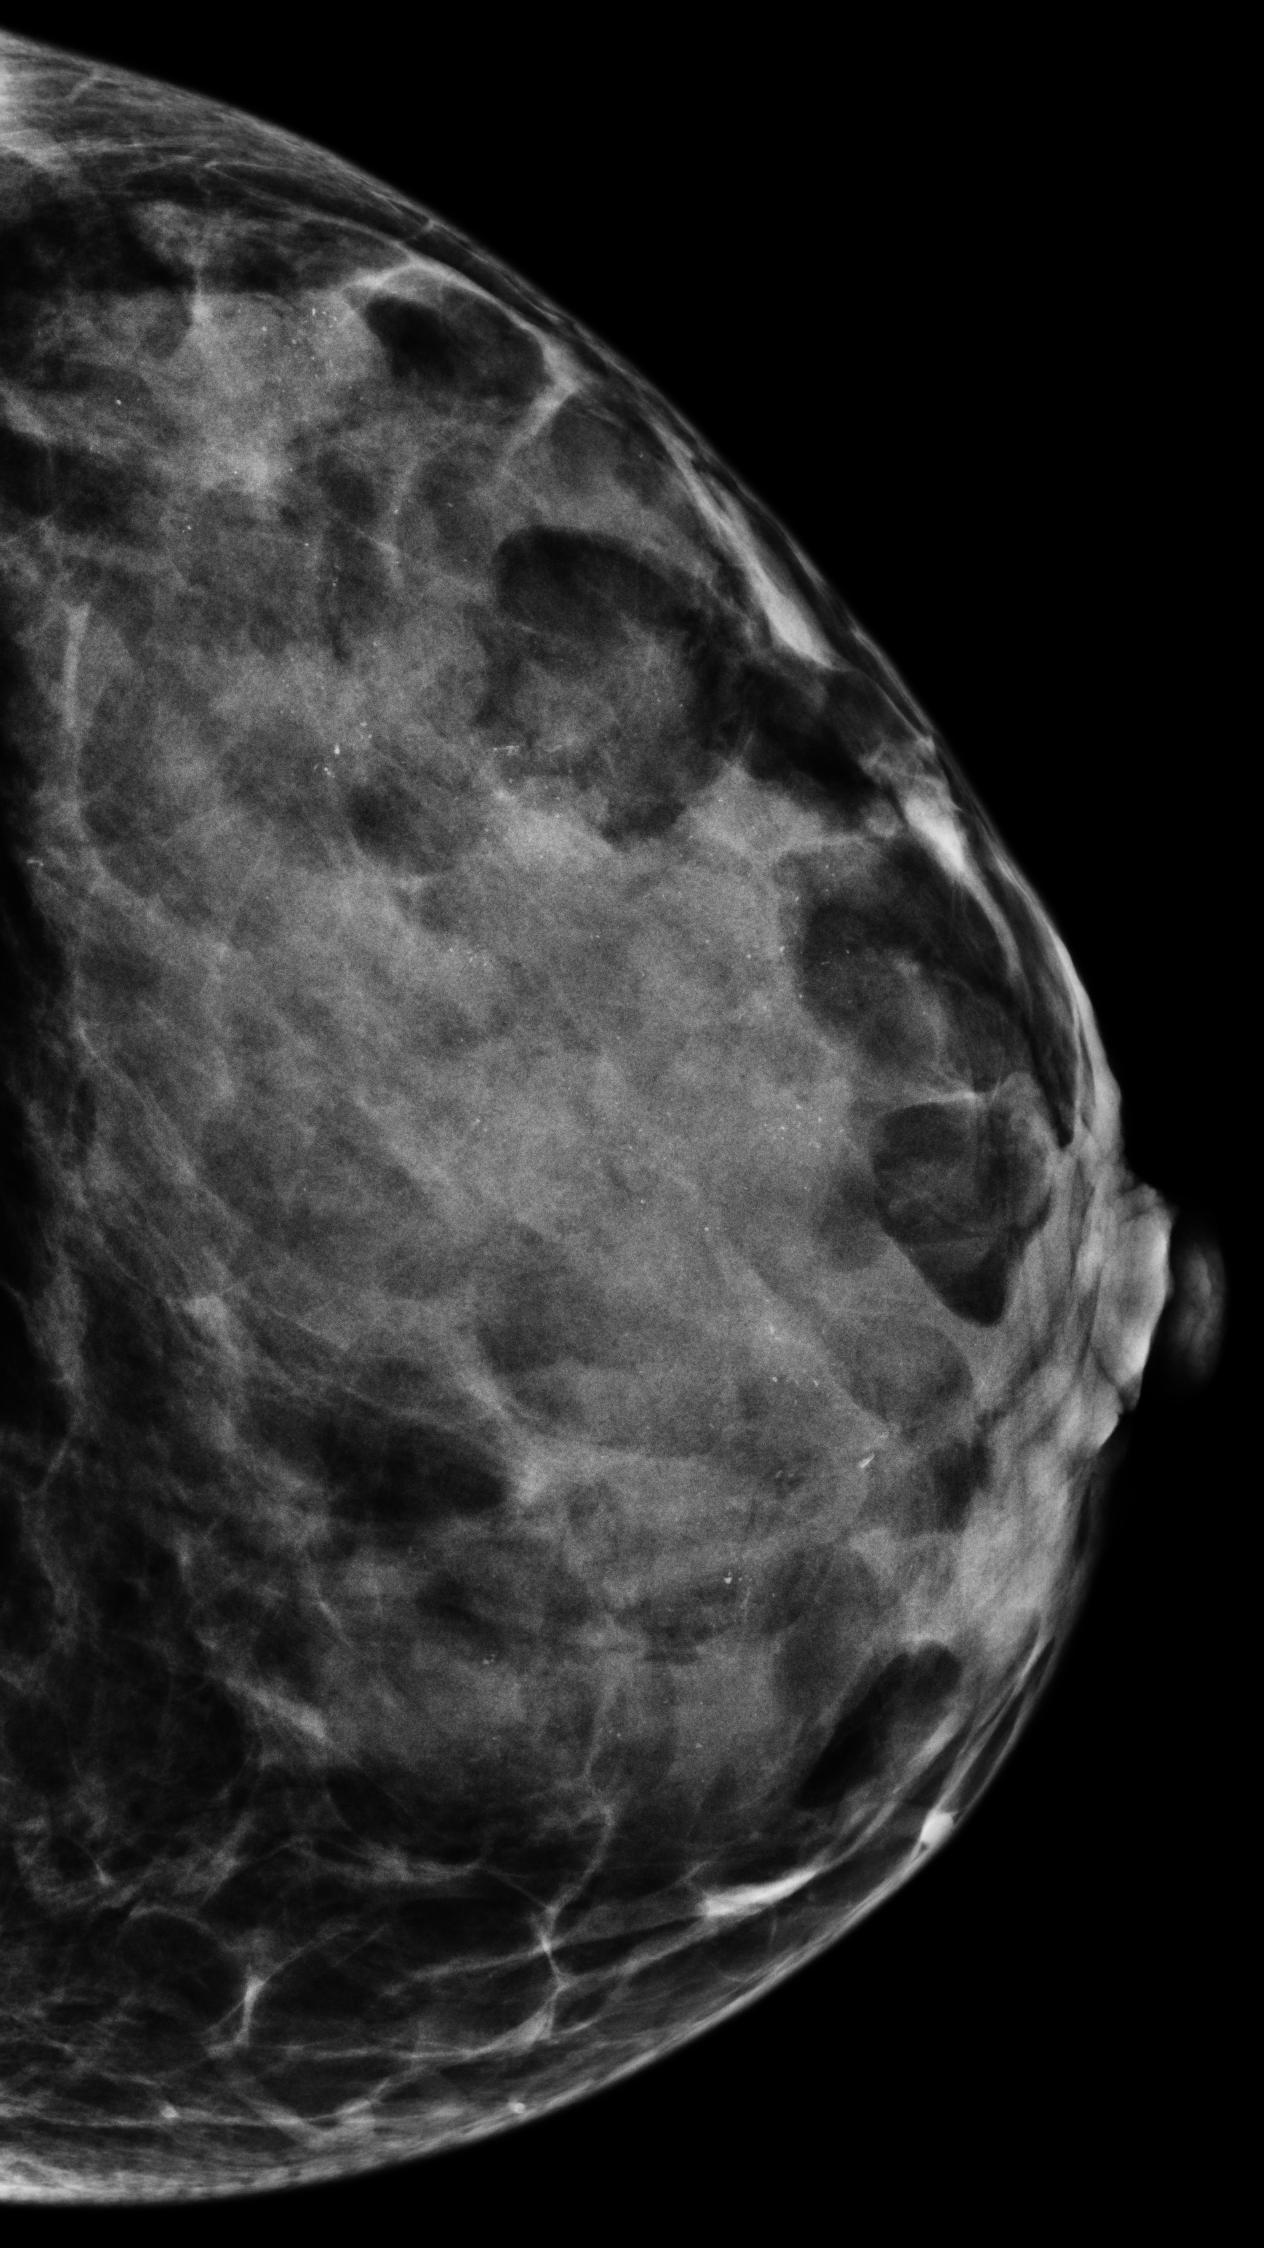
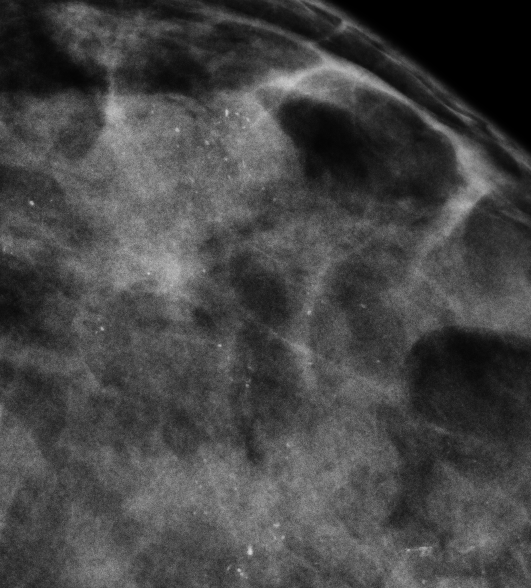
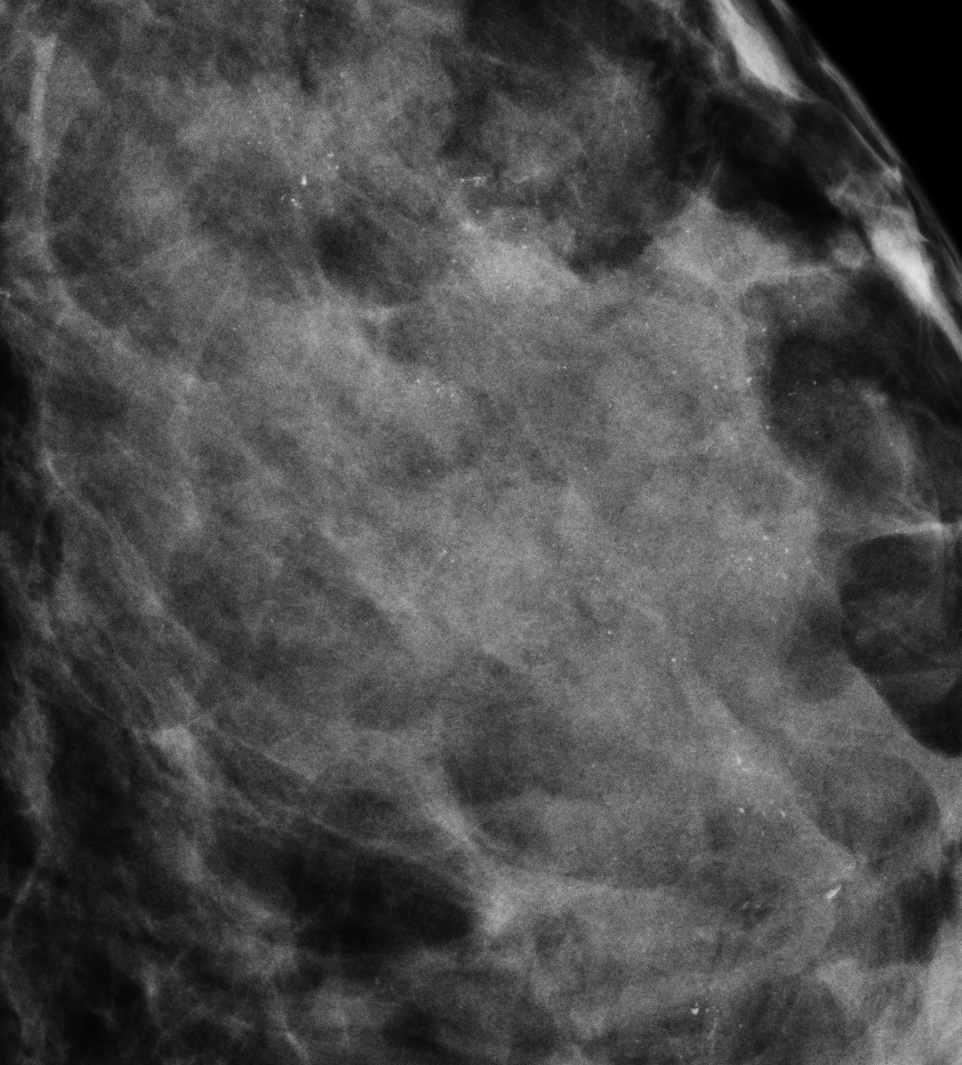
This is the craniocaudal (CC) view of the left breast.
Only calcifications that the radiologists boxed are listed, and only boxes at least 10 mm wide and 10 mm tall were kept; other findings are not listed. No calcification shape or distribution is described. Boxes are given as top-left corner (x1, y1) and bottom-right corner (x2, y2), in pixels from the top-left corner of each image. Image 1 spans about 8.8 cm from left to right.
In image 1, two boxes mark microcalcifications, at (x1=152, y1=237, x2=398, y2=522) and (x1=677, y1=829, x2=897, y2=1273).
Size of the boxes: about 17 x 20 mm and 15 x 31 mm (width x height).
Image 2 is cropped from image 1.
Microcalcifications are marked in image 2 (one box): (x1=65, y1=38, x2=311, y2=323).
Image 2 contains the first of the boxes listed for image 1.
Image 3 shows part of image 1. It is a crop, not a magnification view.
In image 3, the box around the marked calcifications lies at (x1=644, y1=260, x2=864, y2=704).
Image 3 contains the second of the boxes listed for image 1.